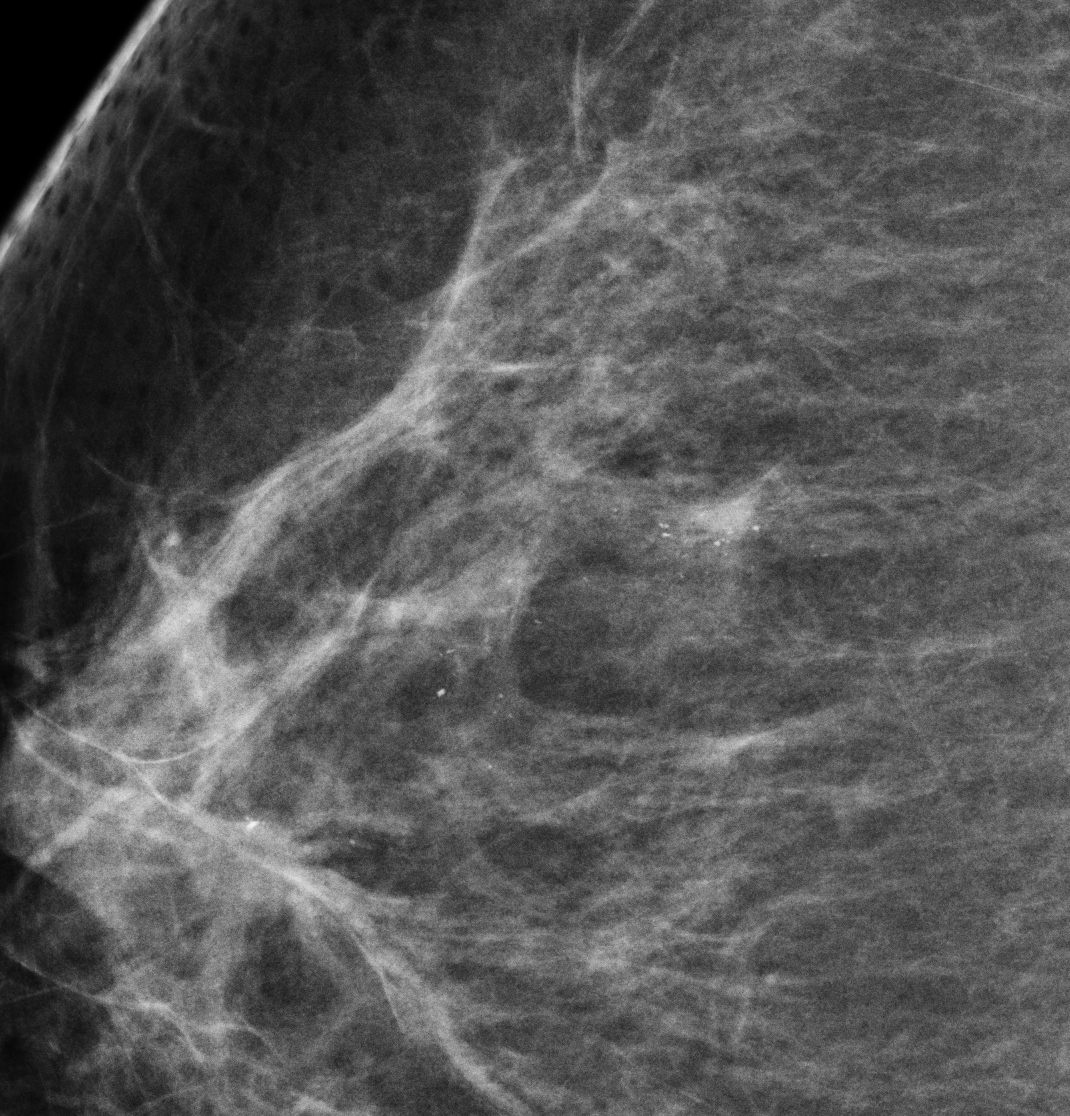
This image is cropped from a mammogram.
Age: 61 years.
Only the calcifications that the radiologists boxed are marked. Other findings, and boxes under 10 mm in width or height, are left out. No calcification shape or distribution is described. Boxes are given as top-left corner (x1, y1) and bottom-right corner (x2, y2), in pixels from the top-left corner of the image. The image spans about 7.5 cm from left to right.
In the image, one box marks microcalcifications, at (x1=590, y1=485, x2=858, y2=630).
Size of the box: about 19 x 10 mm (width x height).